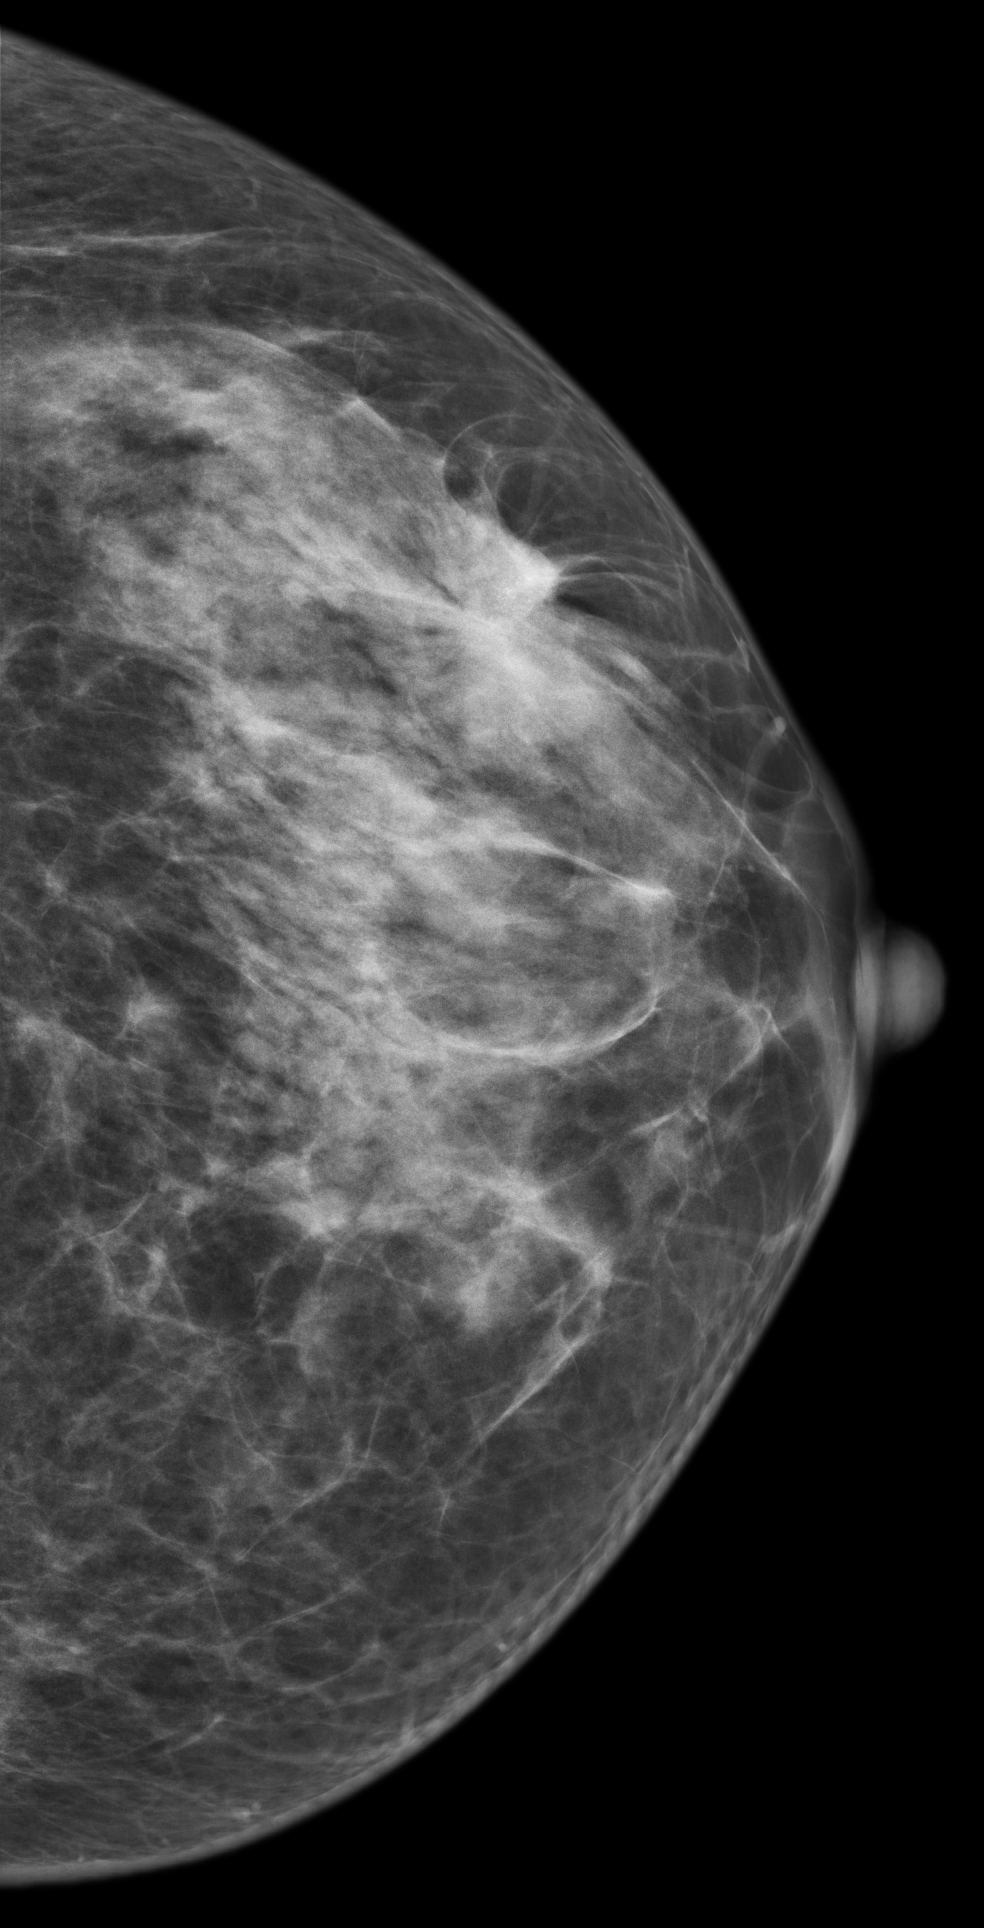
This is the CC view of the left breast.
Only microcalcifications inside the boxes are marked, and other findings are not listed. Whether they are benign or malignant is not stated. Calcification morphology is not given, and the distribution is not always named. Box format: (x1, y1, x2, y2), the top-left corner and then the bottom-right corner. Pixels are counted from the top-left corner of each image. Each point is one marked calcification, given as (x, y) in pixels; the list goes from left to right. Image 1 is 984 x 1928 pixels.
The radiologists marked a microcalcification cluster in image 1: (480, 543, 567, 625).
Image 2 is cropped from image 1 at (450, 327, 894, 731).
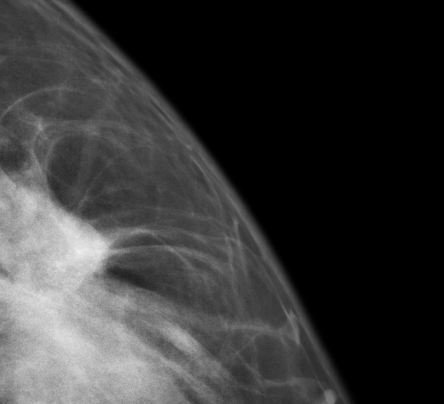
Within this crop (image 2) the box around the marked calcifications lies at (30, 216, 117, 298).
5 individual microcalcifications are marked in image 2: (60, 263), (64, 271), (79, 251), (79, 273), (90, 264).